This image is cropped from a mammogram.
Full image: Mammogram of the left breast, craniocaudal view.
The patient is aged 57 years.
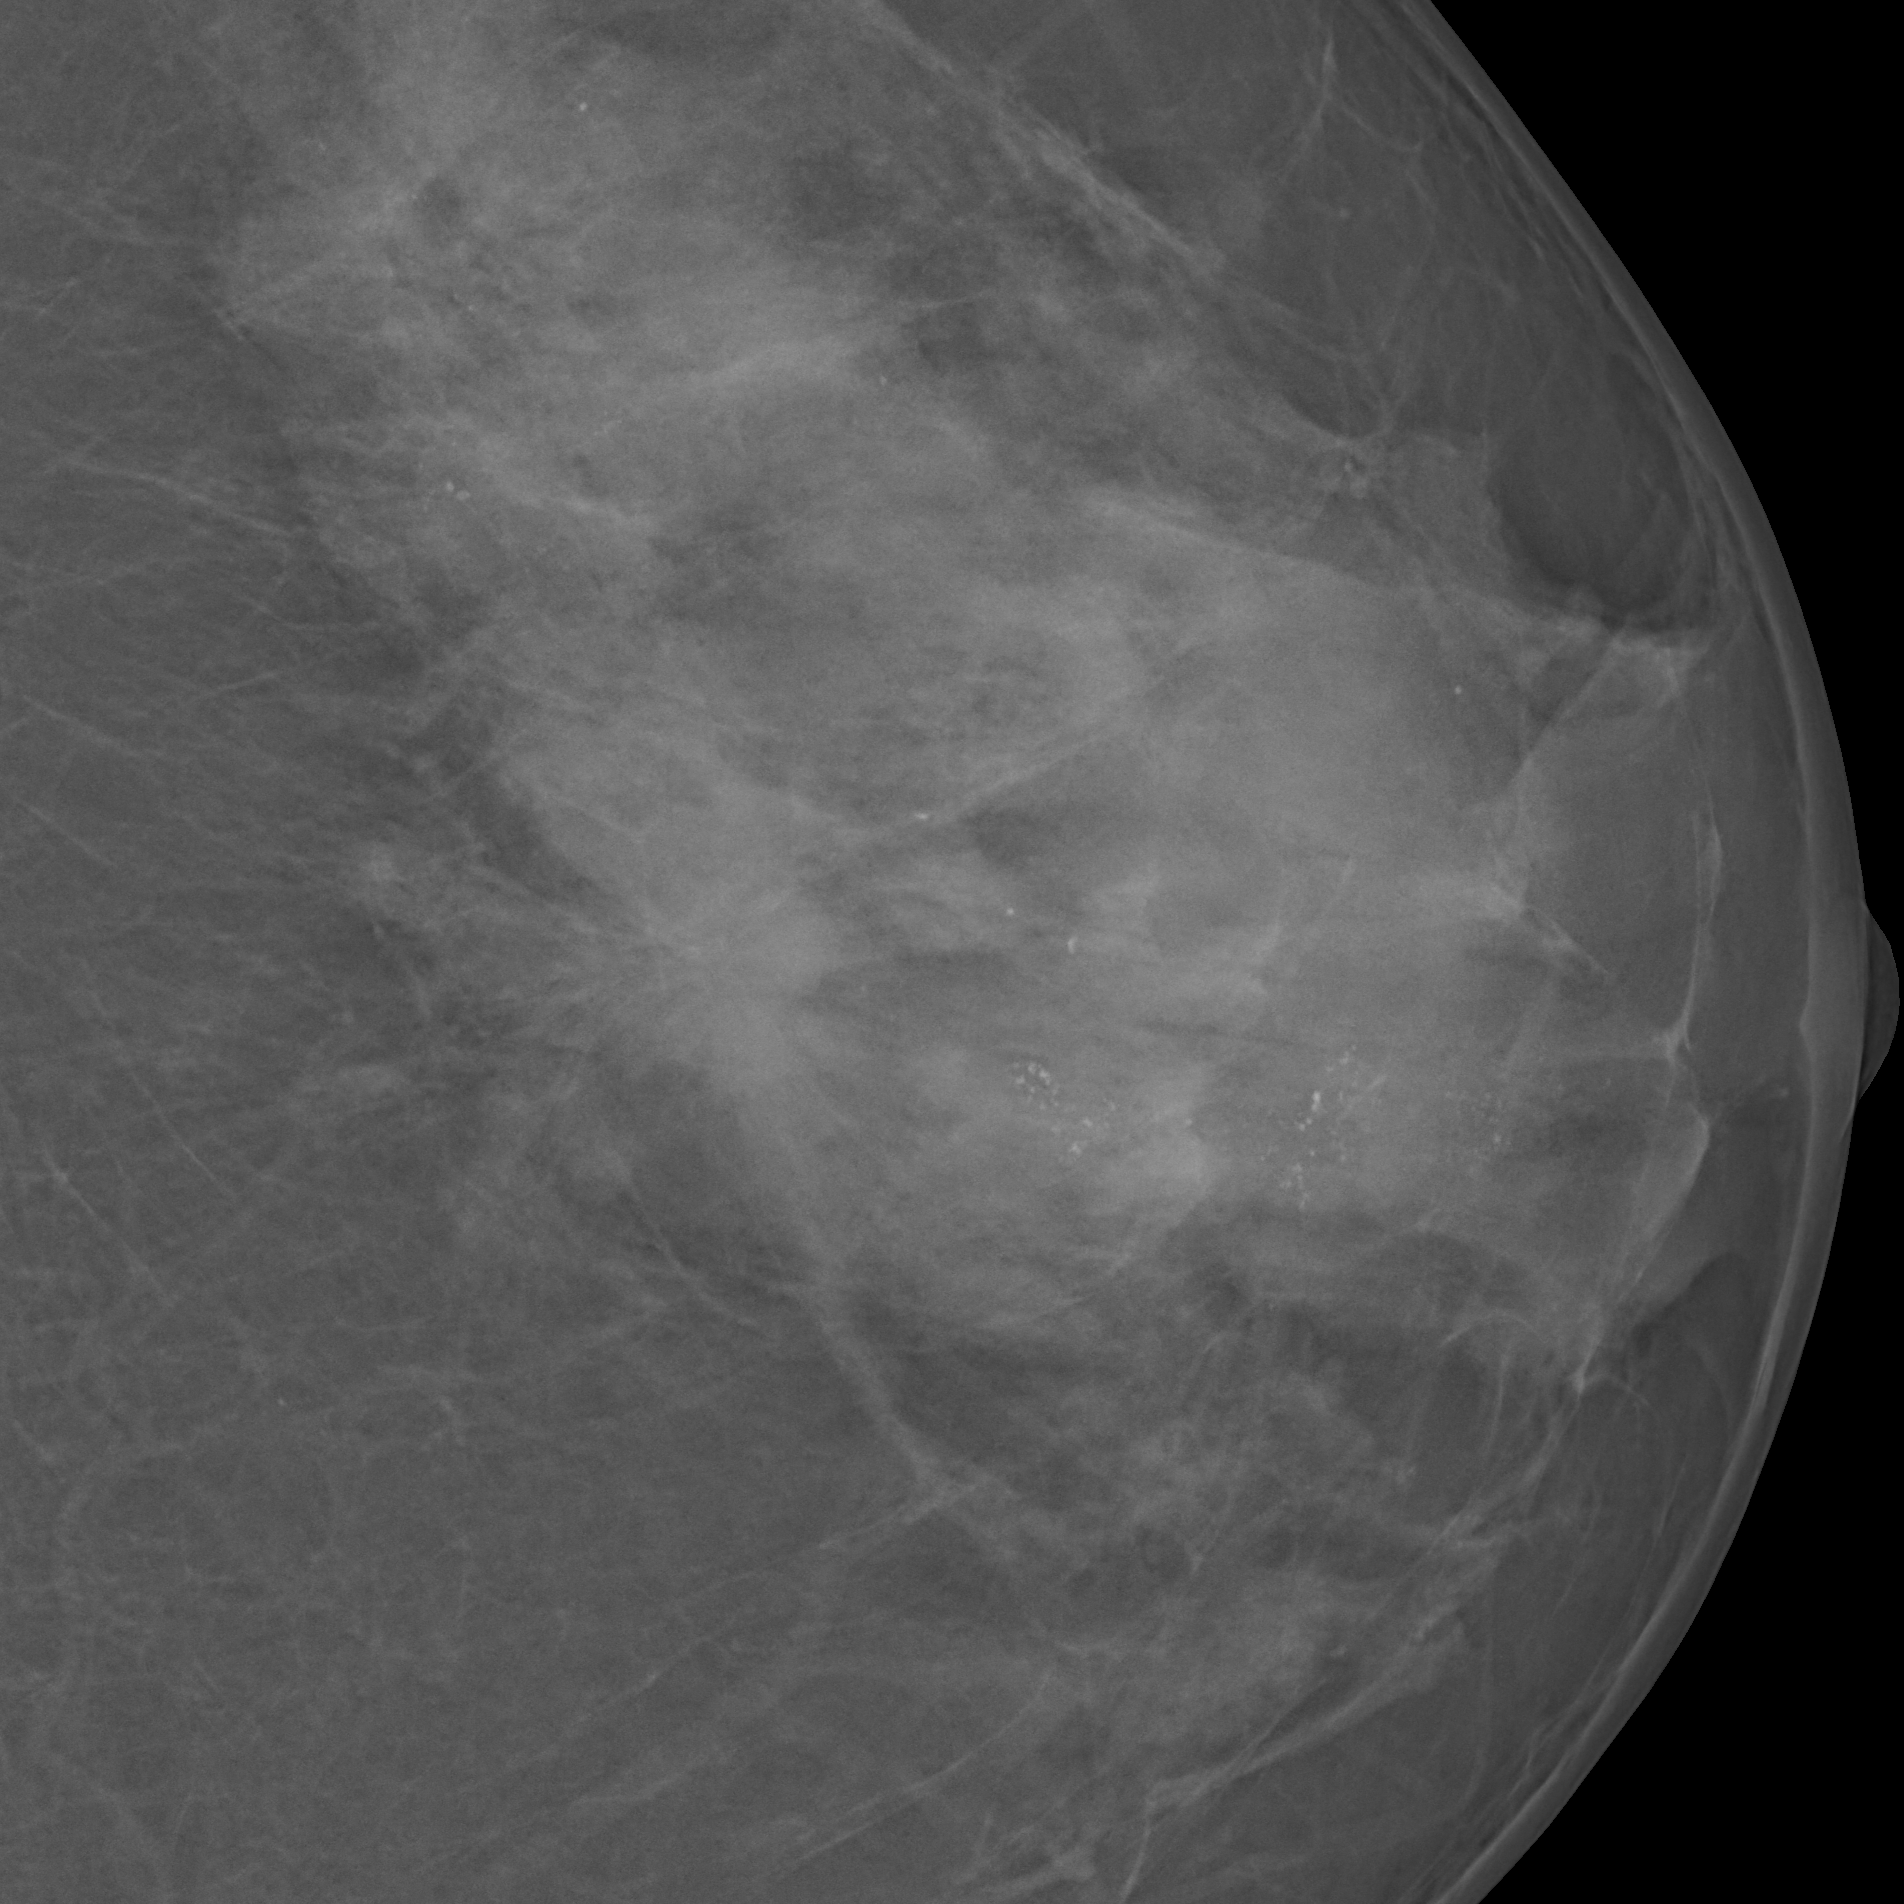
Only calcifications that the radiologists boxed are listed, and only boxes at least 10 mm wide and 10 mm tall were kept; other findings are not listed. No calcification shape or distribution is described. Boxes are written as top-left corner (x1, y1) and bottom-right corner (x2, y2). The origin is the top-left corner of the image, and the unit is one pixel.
The radiologists marked calcifications: {"x1": 964, "y1": 980, "x2": 1650, "y2": 1198}.